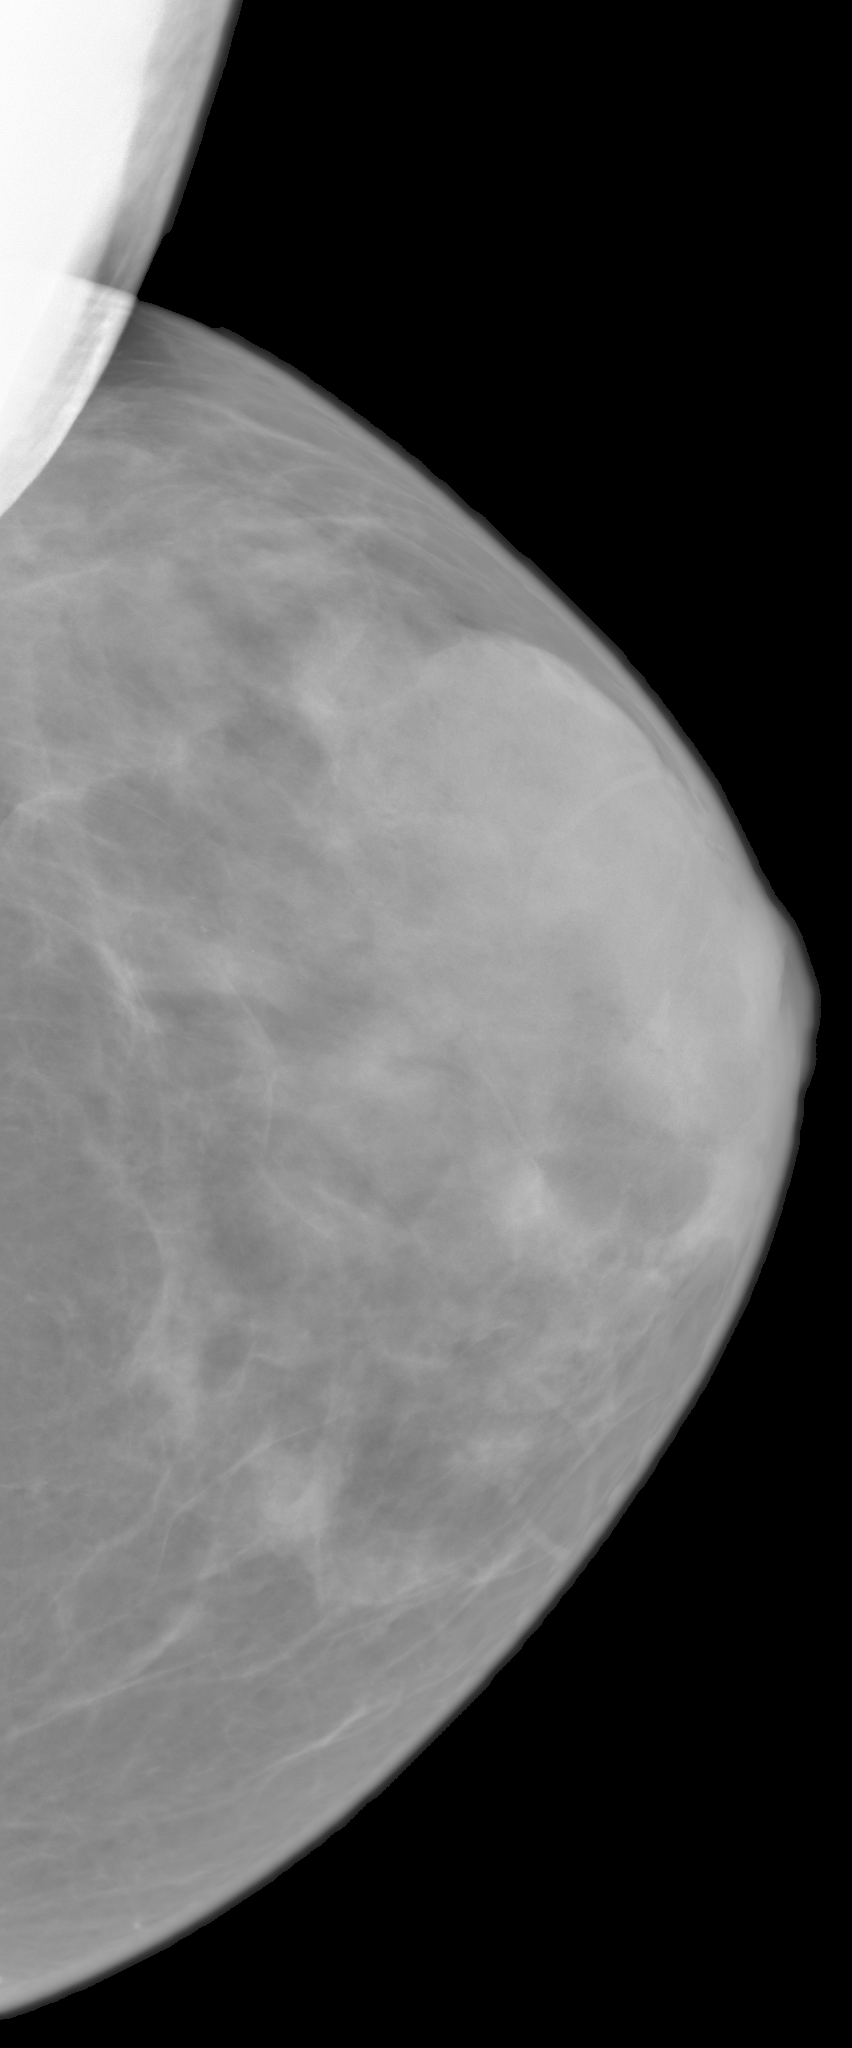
Examination: mammography. Left breast, CC view.
Mammography unit: GE.
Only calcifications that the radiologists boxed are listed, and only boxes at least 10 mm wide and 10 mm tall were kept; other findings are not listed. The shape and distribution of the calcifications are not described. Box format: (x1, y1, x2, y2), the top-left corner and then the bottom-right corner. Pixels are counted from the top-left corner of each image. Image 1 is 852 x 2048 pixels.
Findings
In image 1, one box marks calcifications, at (163, 884, 294, 987).
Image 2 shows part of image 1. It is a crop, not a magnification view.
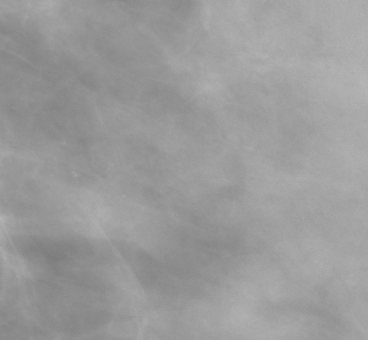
Within this crop (image 2) the box around the marked calcifications lies at (34, 129, 165, 232).